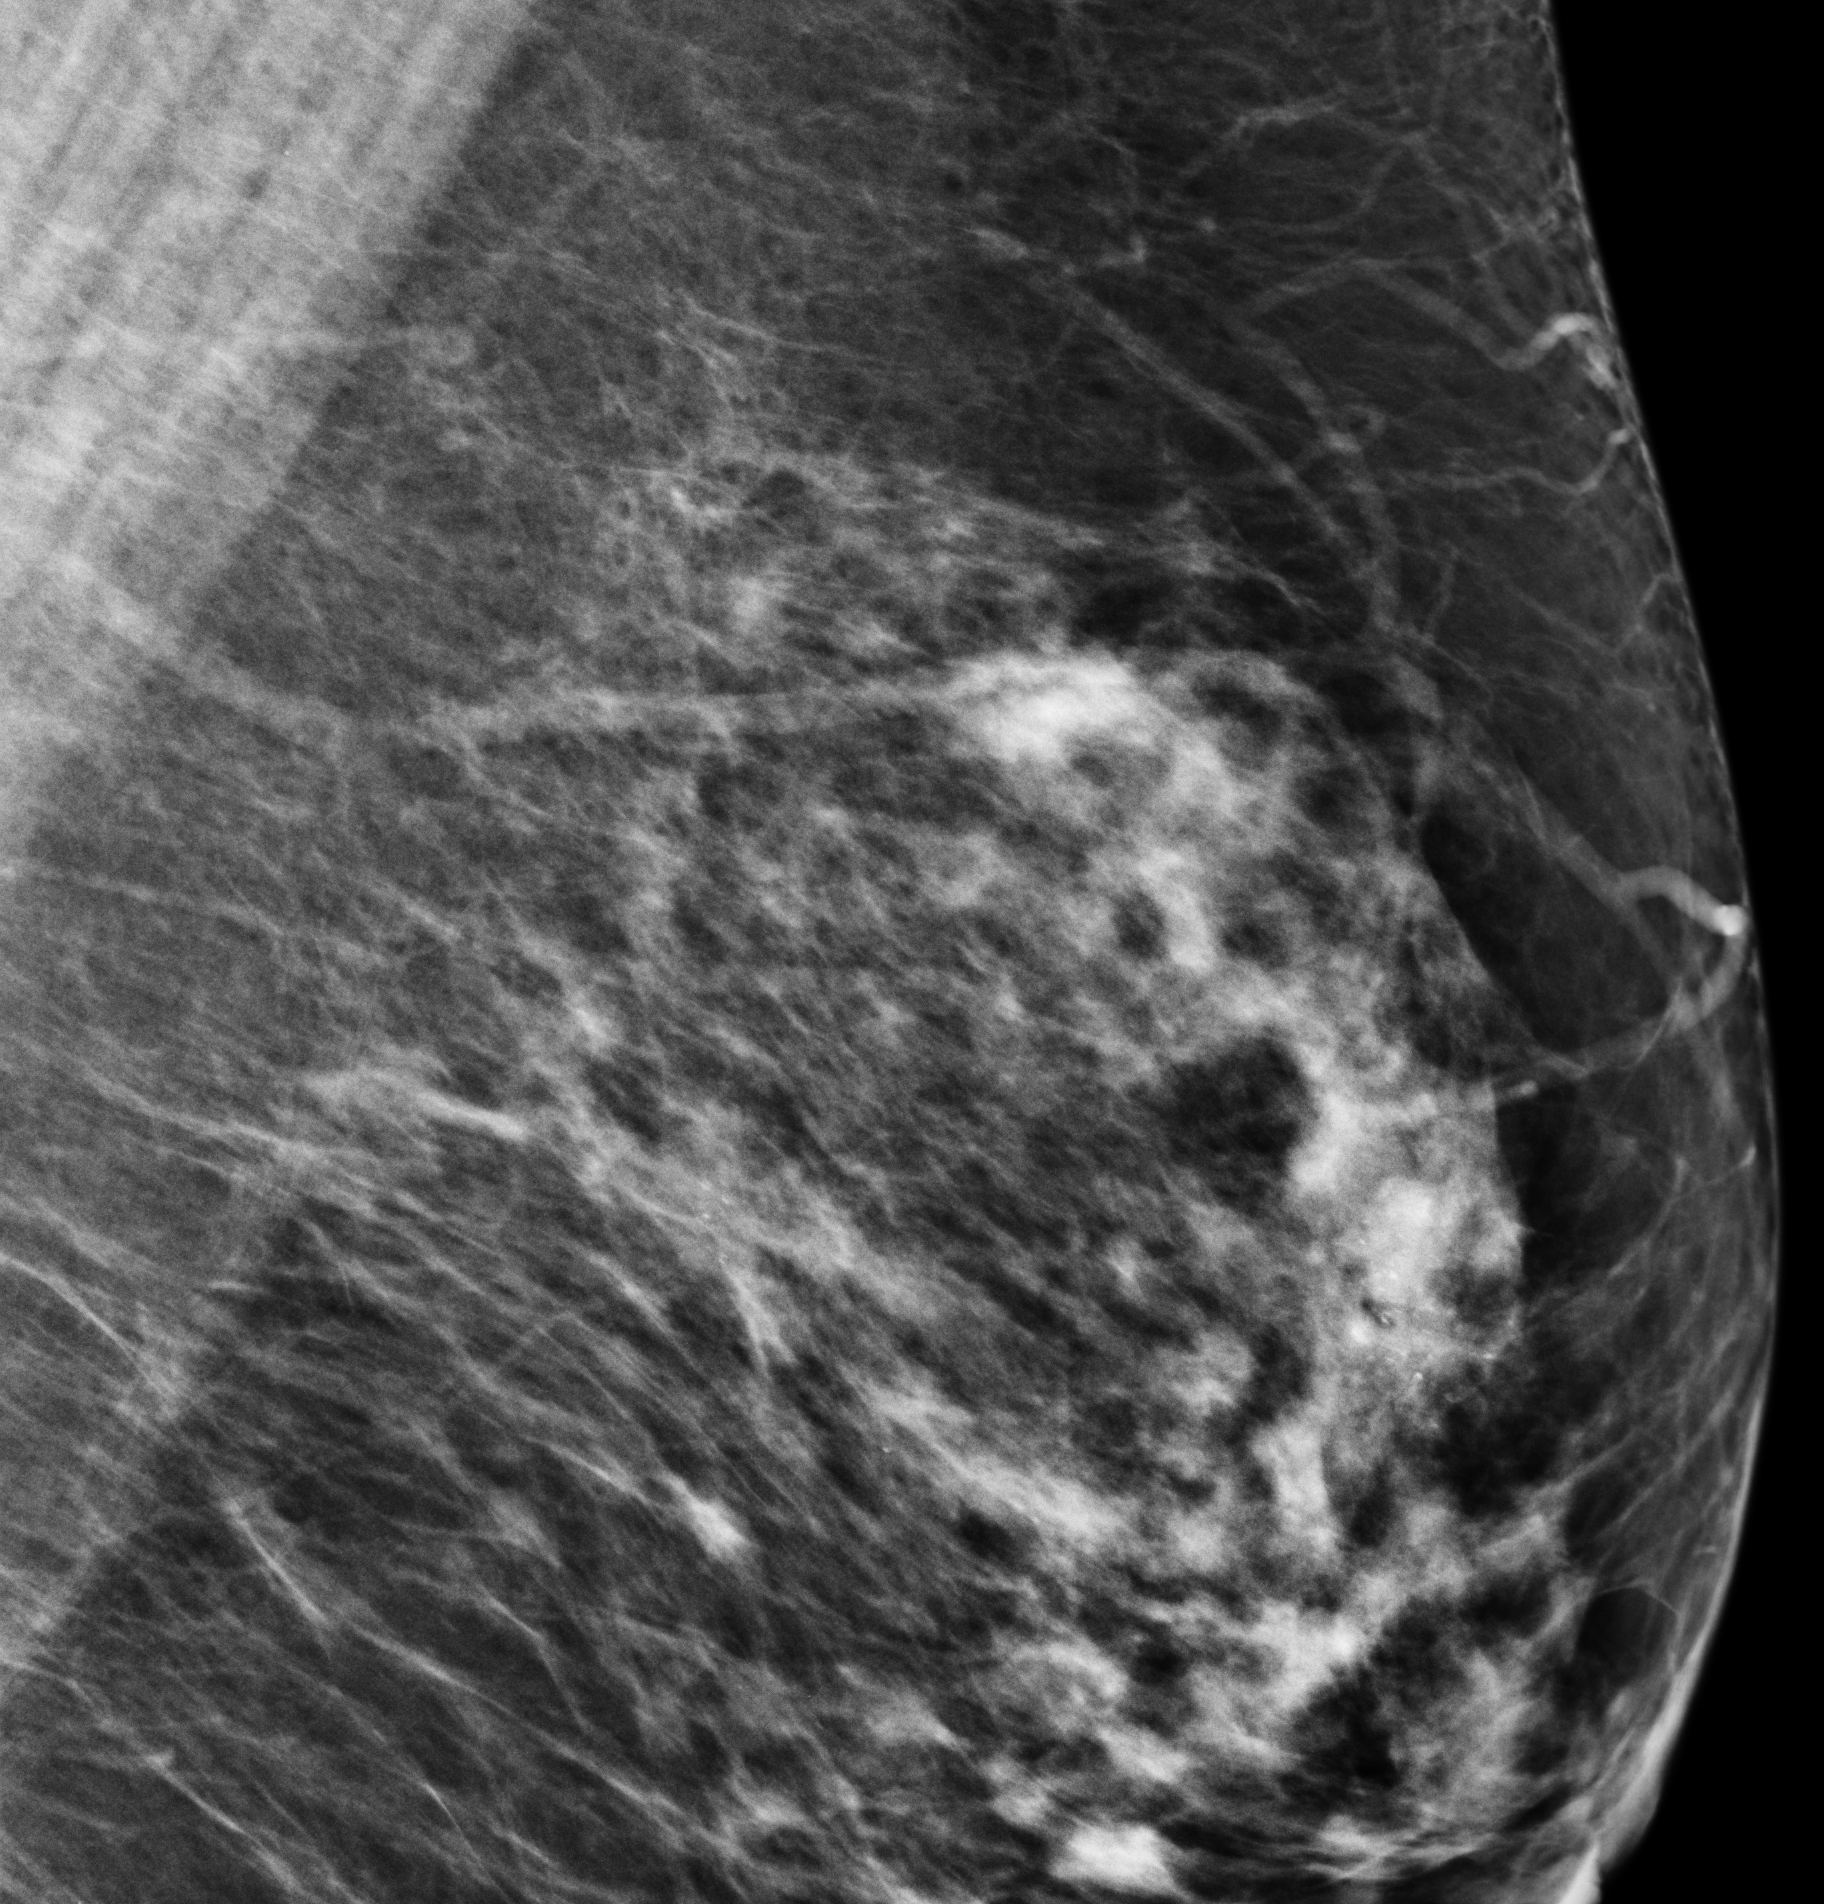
Close-up crop from a mammogram.
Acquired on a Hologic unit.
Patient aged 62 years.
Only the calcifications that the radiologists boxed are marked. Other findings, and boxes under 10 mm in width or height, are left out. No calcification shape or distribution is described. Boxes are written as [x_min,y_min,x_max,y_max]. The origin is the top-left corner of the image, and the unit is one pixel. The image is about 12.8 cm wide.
In the image, one box marks microcalcifications, at [641,1108,1553,1514].
Size of the box: about 64 x 28 mm (width x height).